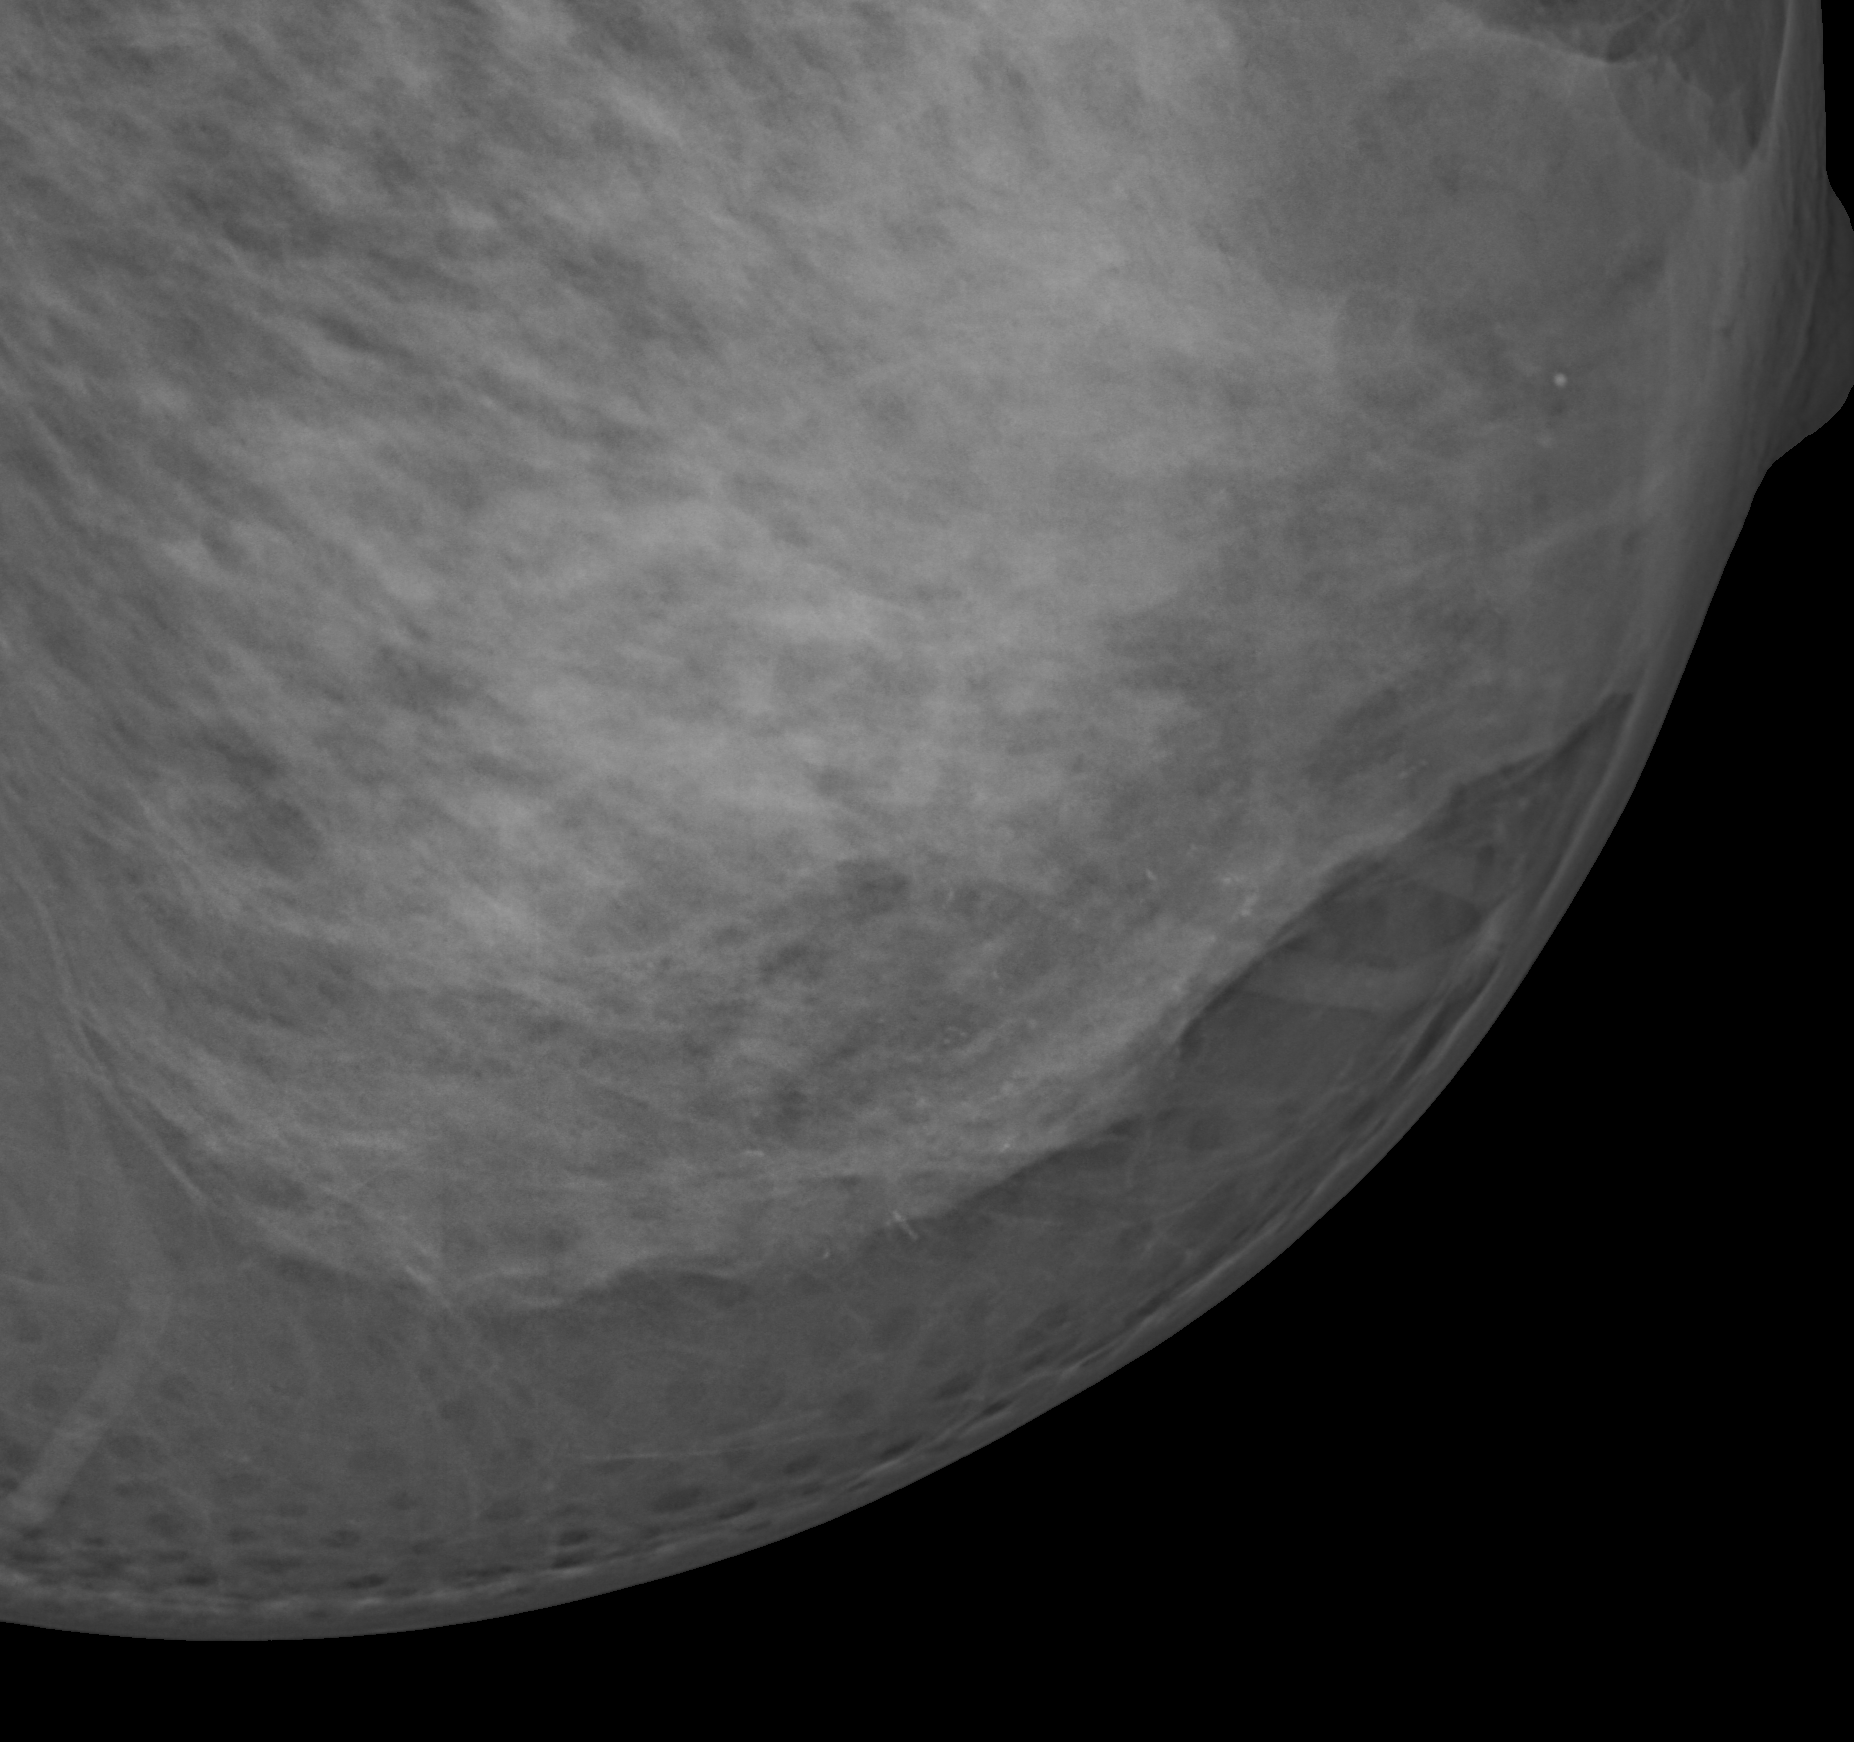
Close-up crop from a mammogram.
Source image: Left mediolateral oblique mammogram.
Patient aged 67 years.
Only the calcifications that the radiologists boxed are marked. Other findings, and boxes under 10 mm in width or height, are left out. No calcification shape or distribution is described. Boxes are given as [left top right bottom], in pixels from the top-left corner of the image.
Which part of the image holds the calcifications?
The radiologists marked calcifications: [724 842 1290 1236].